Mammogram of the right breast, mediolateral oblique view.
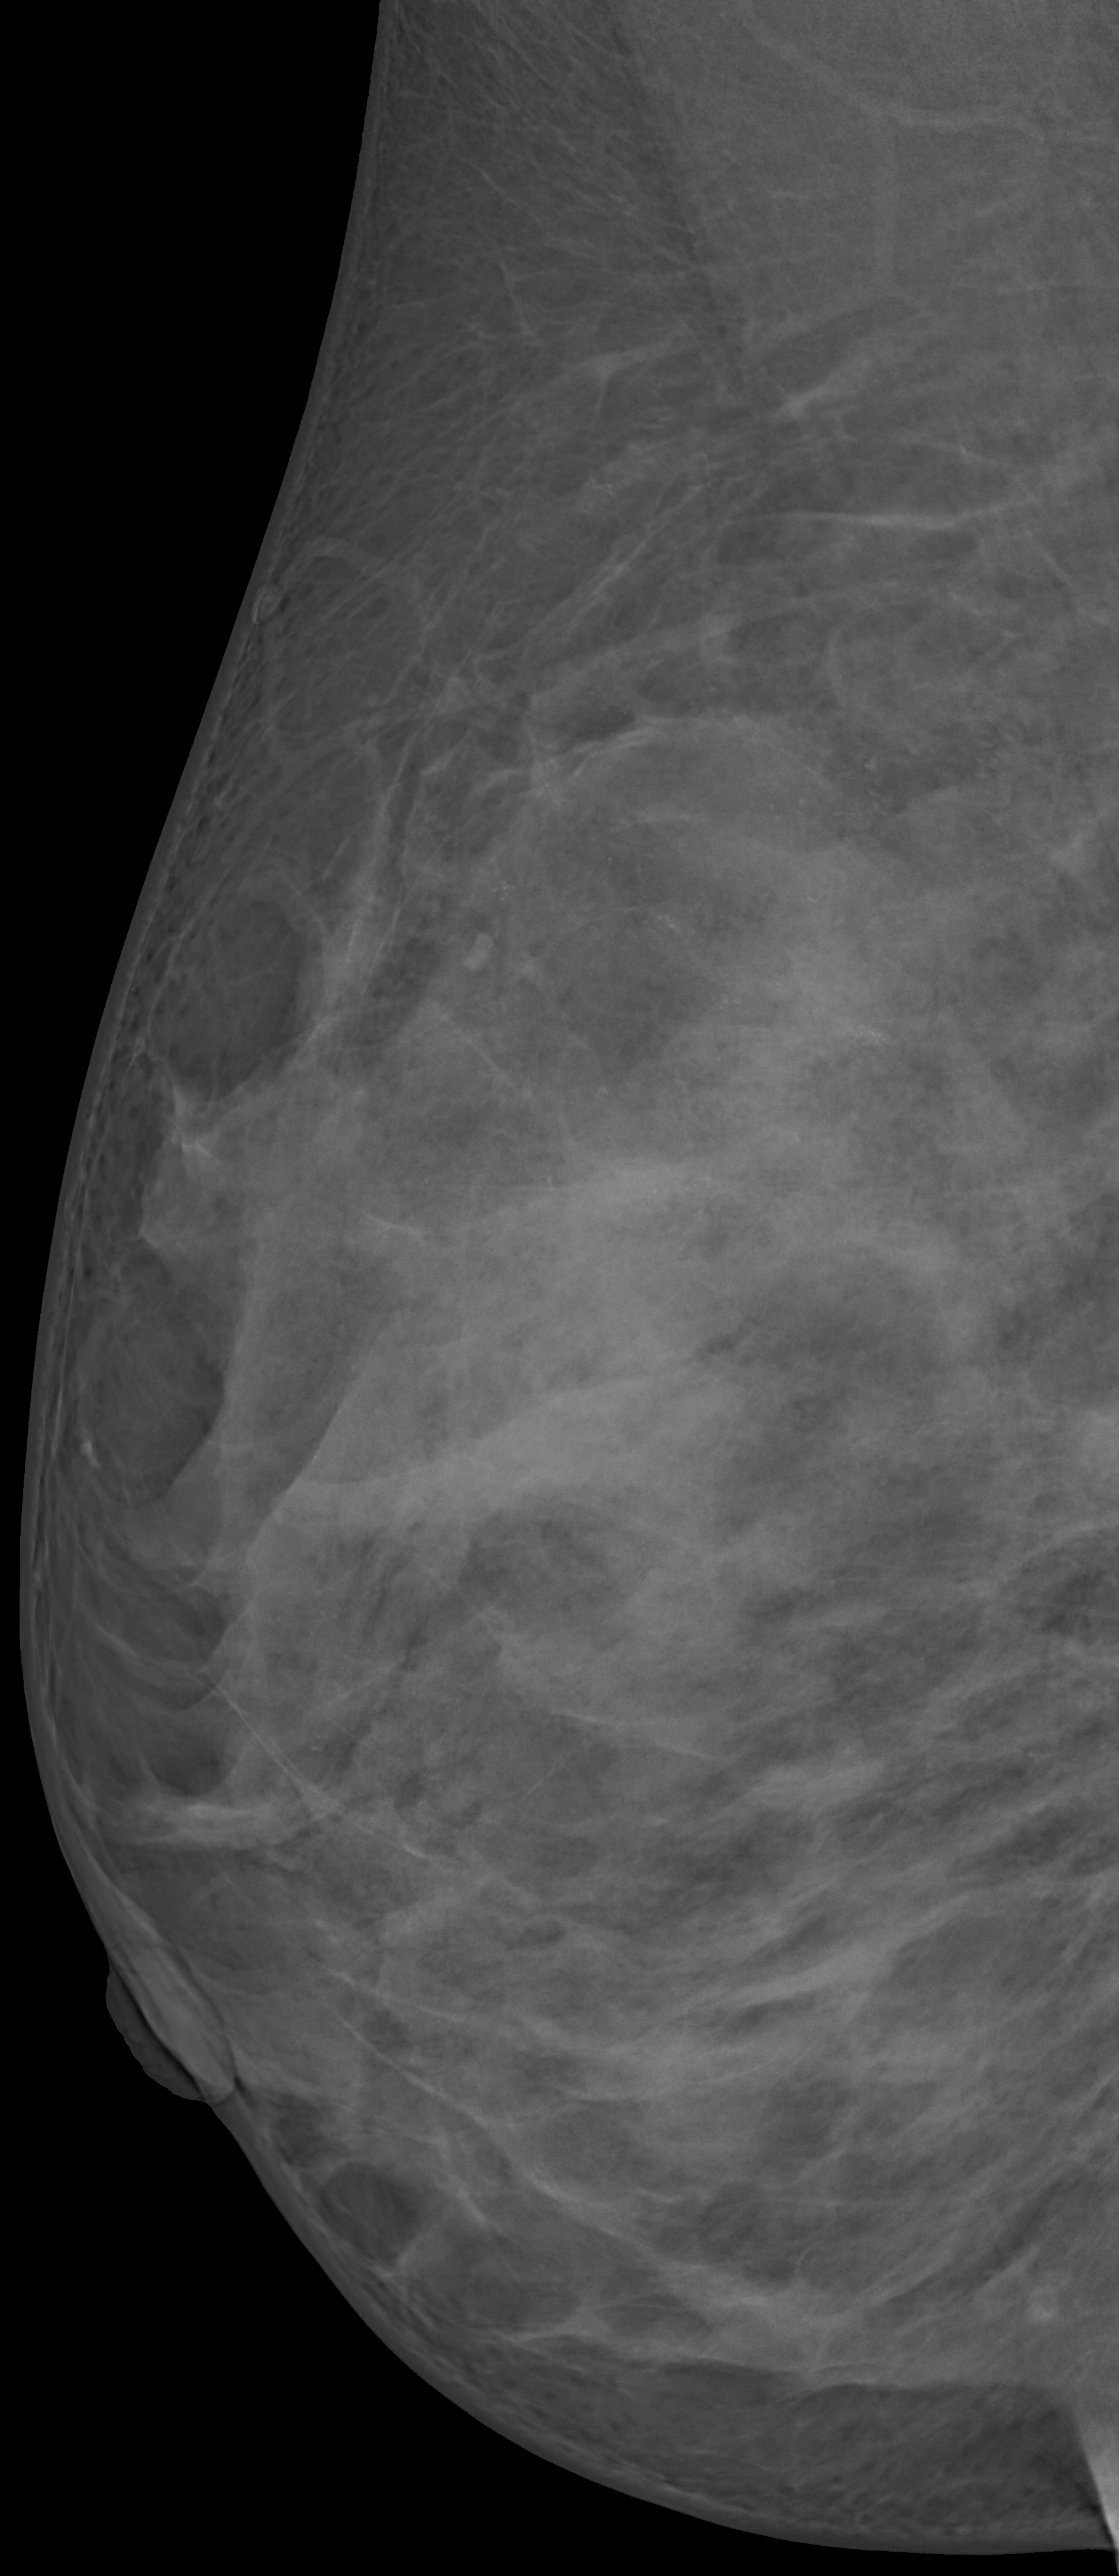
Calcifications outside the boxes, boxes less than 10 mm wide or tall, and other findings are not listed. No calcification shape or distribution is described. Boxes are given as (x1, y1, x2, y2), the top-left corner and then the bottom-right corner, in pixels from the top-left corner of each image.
In image 1, one box marks microcalcifications, at (406, 702, 970, 1247).
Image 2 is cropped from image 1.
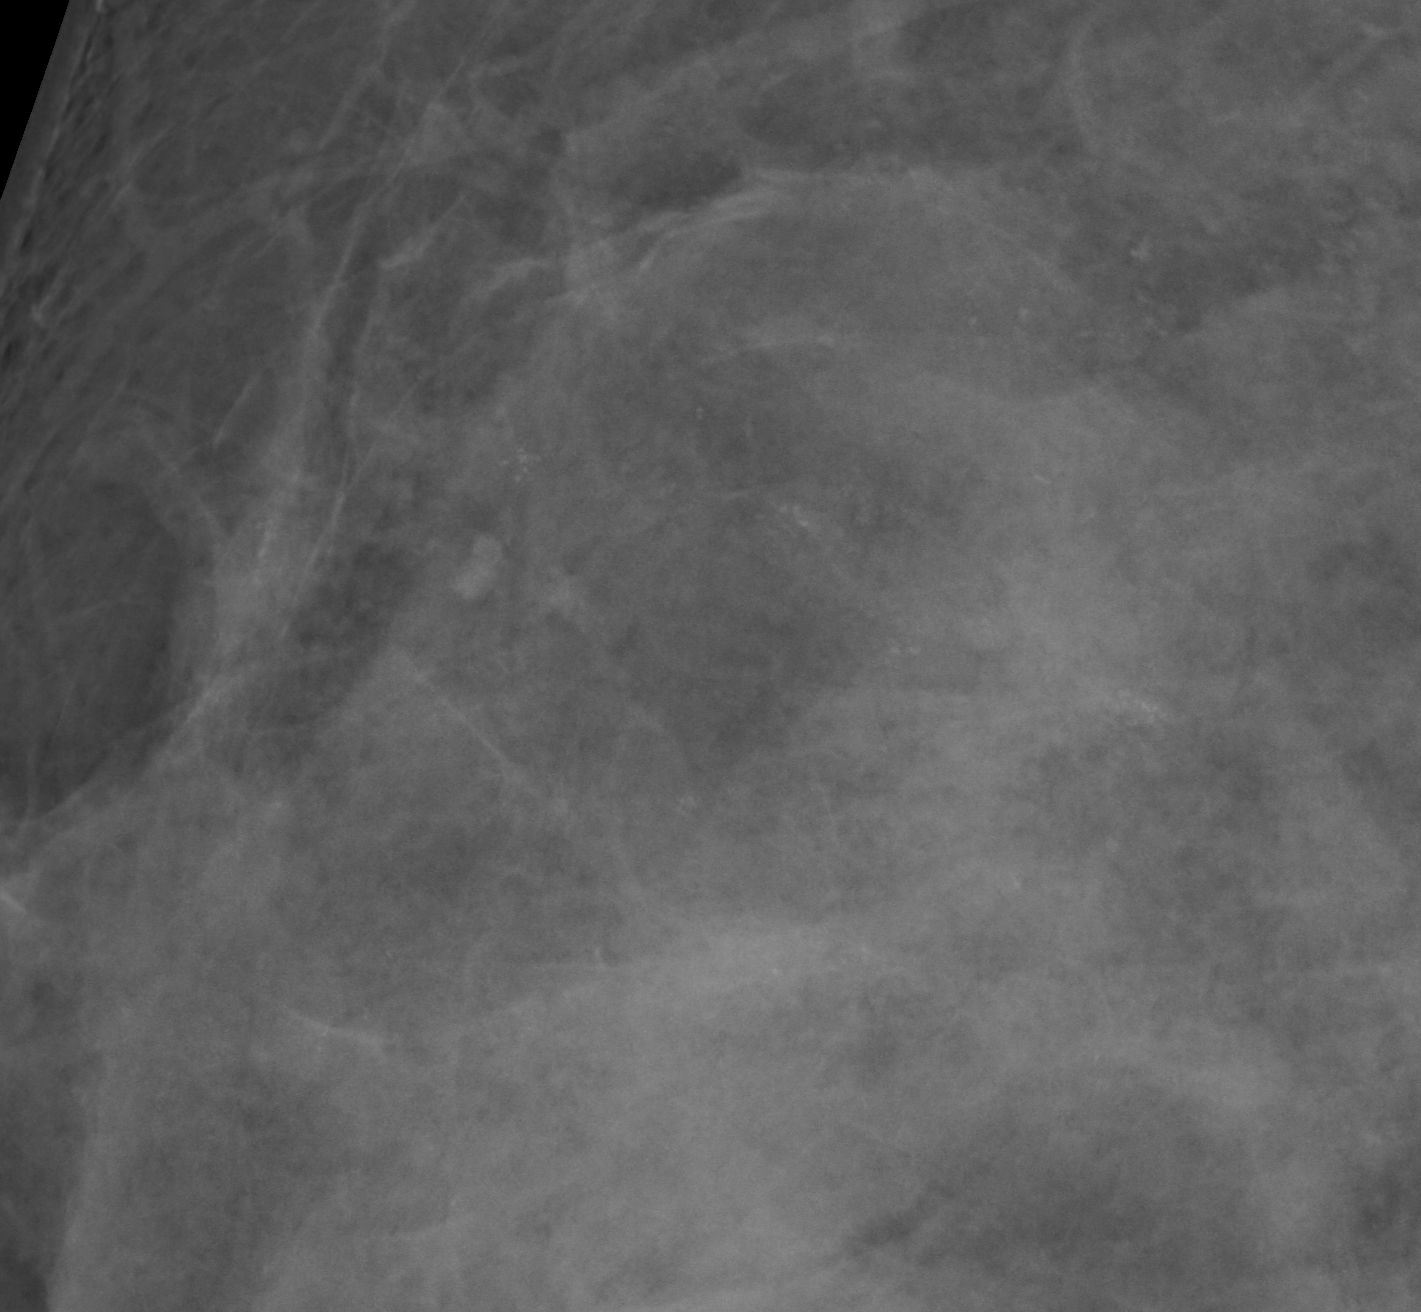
In image 2, the box around the marked calcifications lies at (355, 145, 1308, 1066).